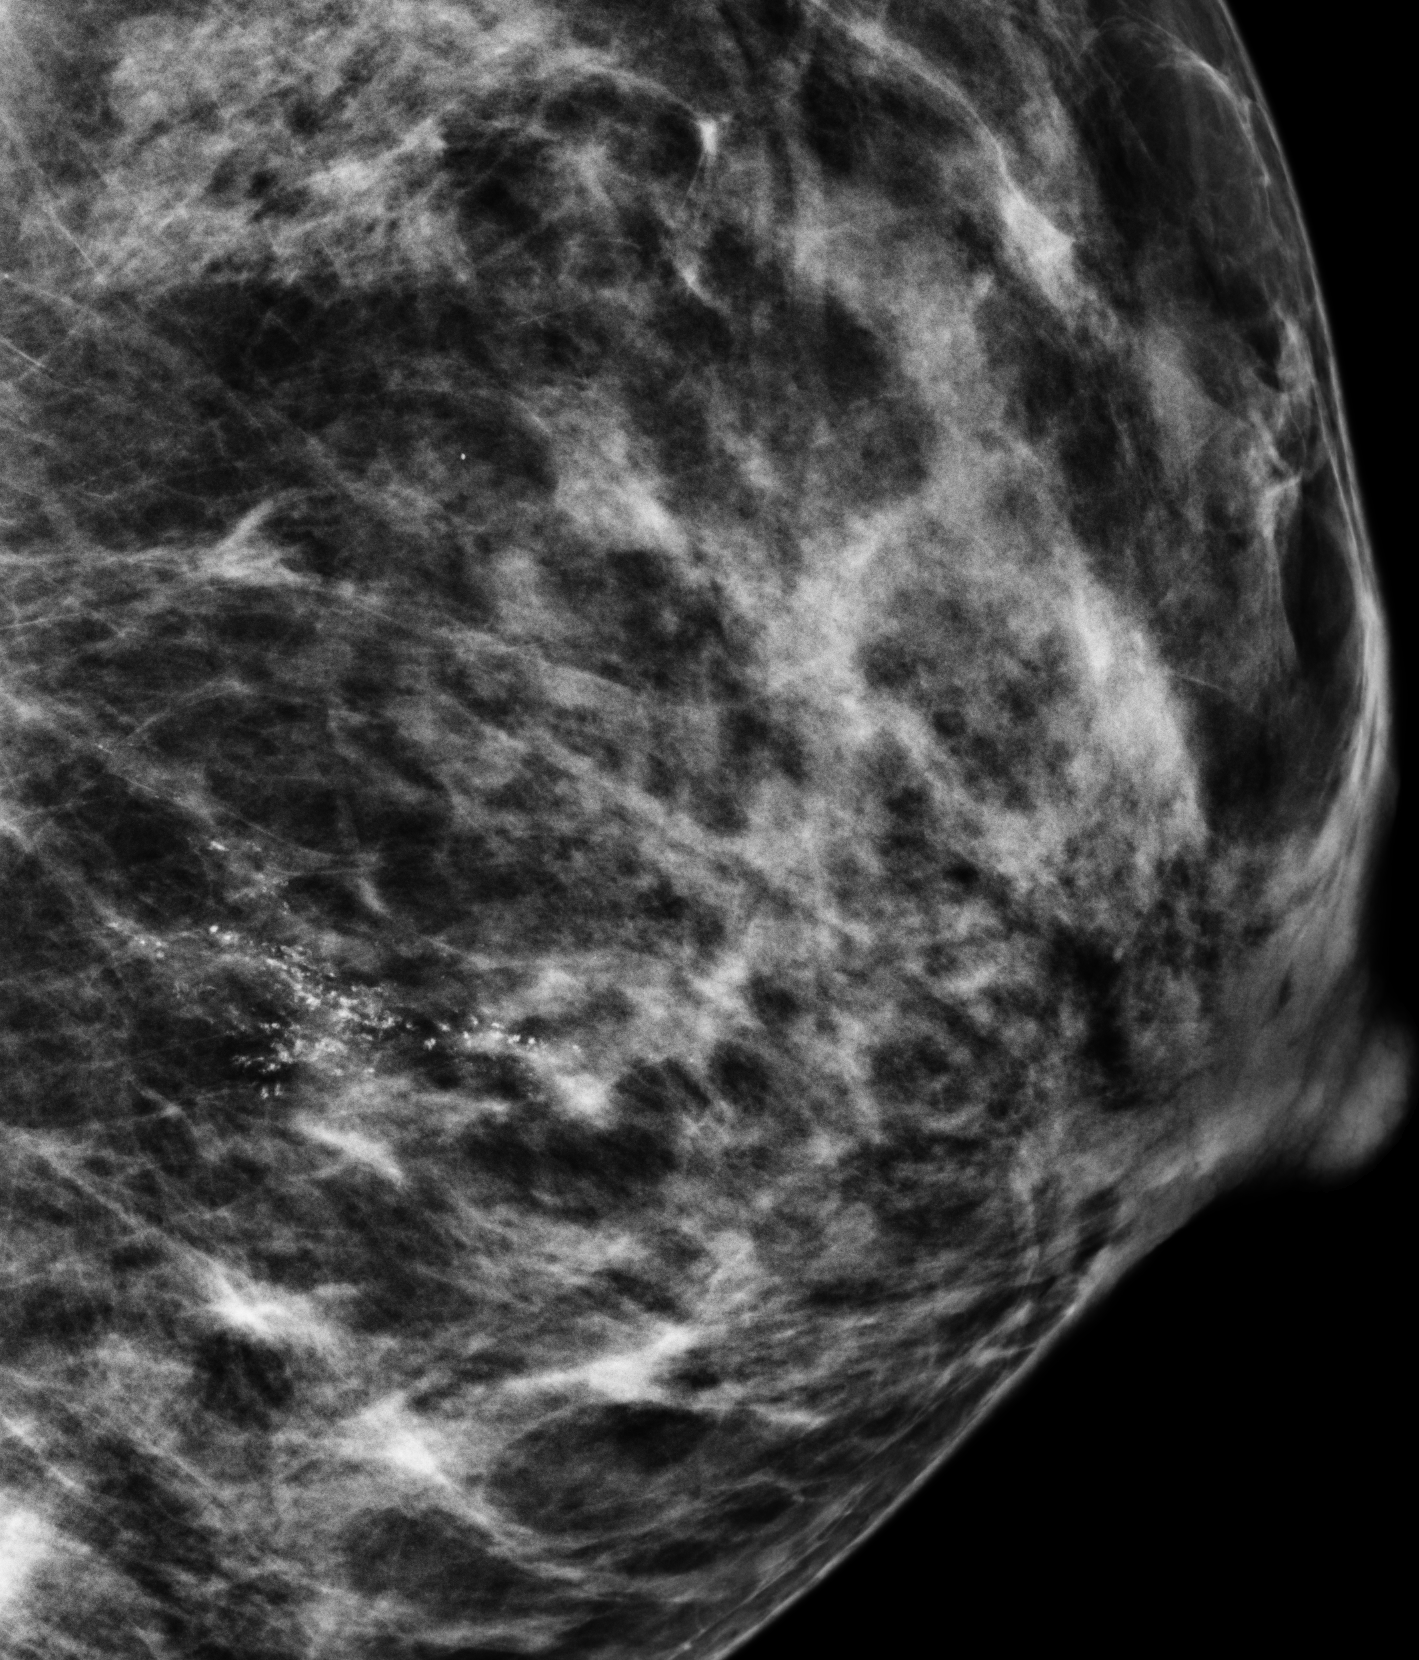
This image is cropped from a mammogram.
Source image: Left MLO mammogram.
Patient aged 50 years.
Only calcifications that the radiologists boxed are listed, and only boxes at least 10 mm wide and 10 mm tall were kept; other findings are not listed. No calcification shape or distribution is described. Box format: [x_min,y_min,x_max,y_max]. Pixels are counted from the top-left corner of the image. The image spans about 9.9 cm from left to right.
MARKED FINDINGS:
In the image, one box marks calcifications, at [43,764,598,1319].
The box measures about 39 x 39 mm (width x height).